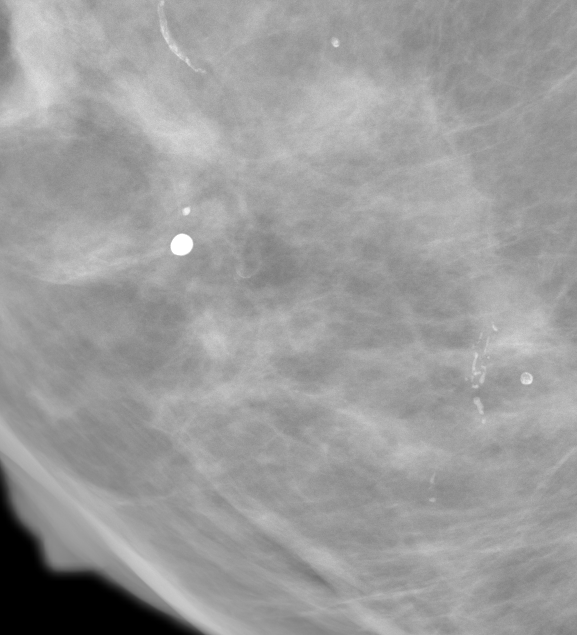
Part of a mammogram, cropped from the full view.
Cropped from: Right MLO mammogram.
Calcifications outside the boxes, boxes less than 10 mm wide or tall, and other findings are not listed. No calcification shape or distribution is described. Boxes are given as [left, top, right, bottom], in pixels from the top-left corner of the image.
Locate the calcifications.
Microcalcifications are marked (one box): [433, 291, 541, 447].